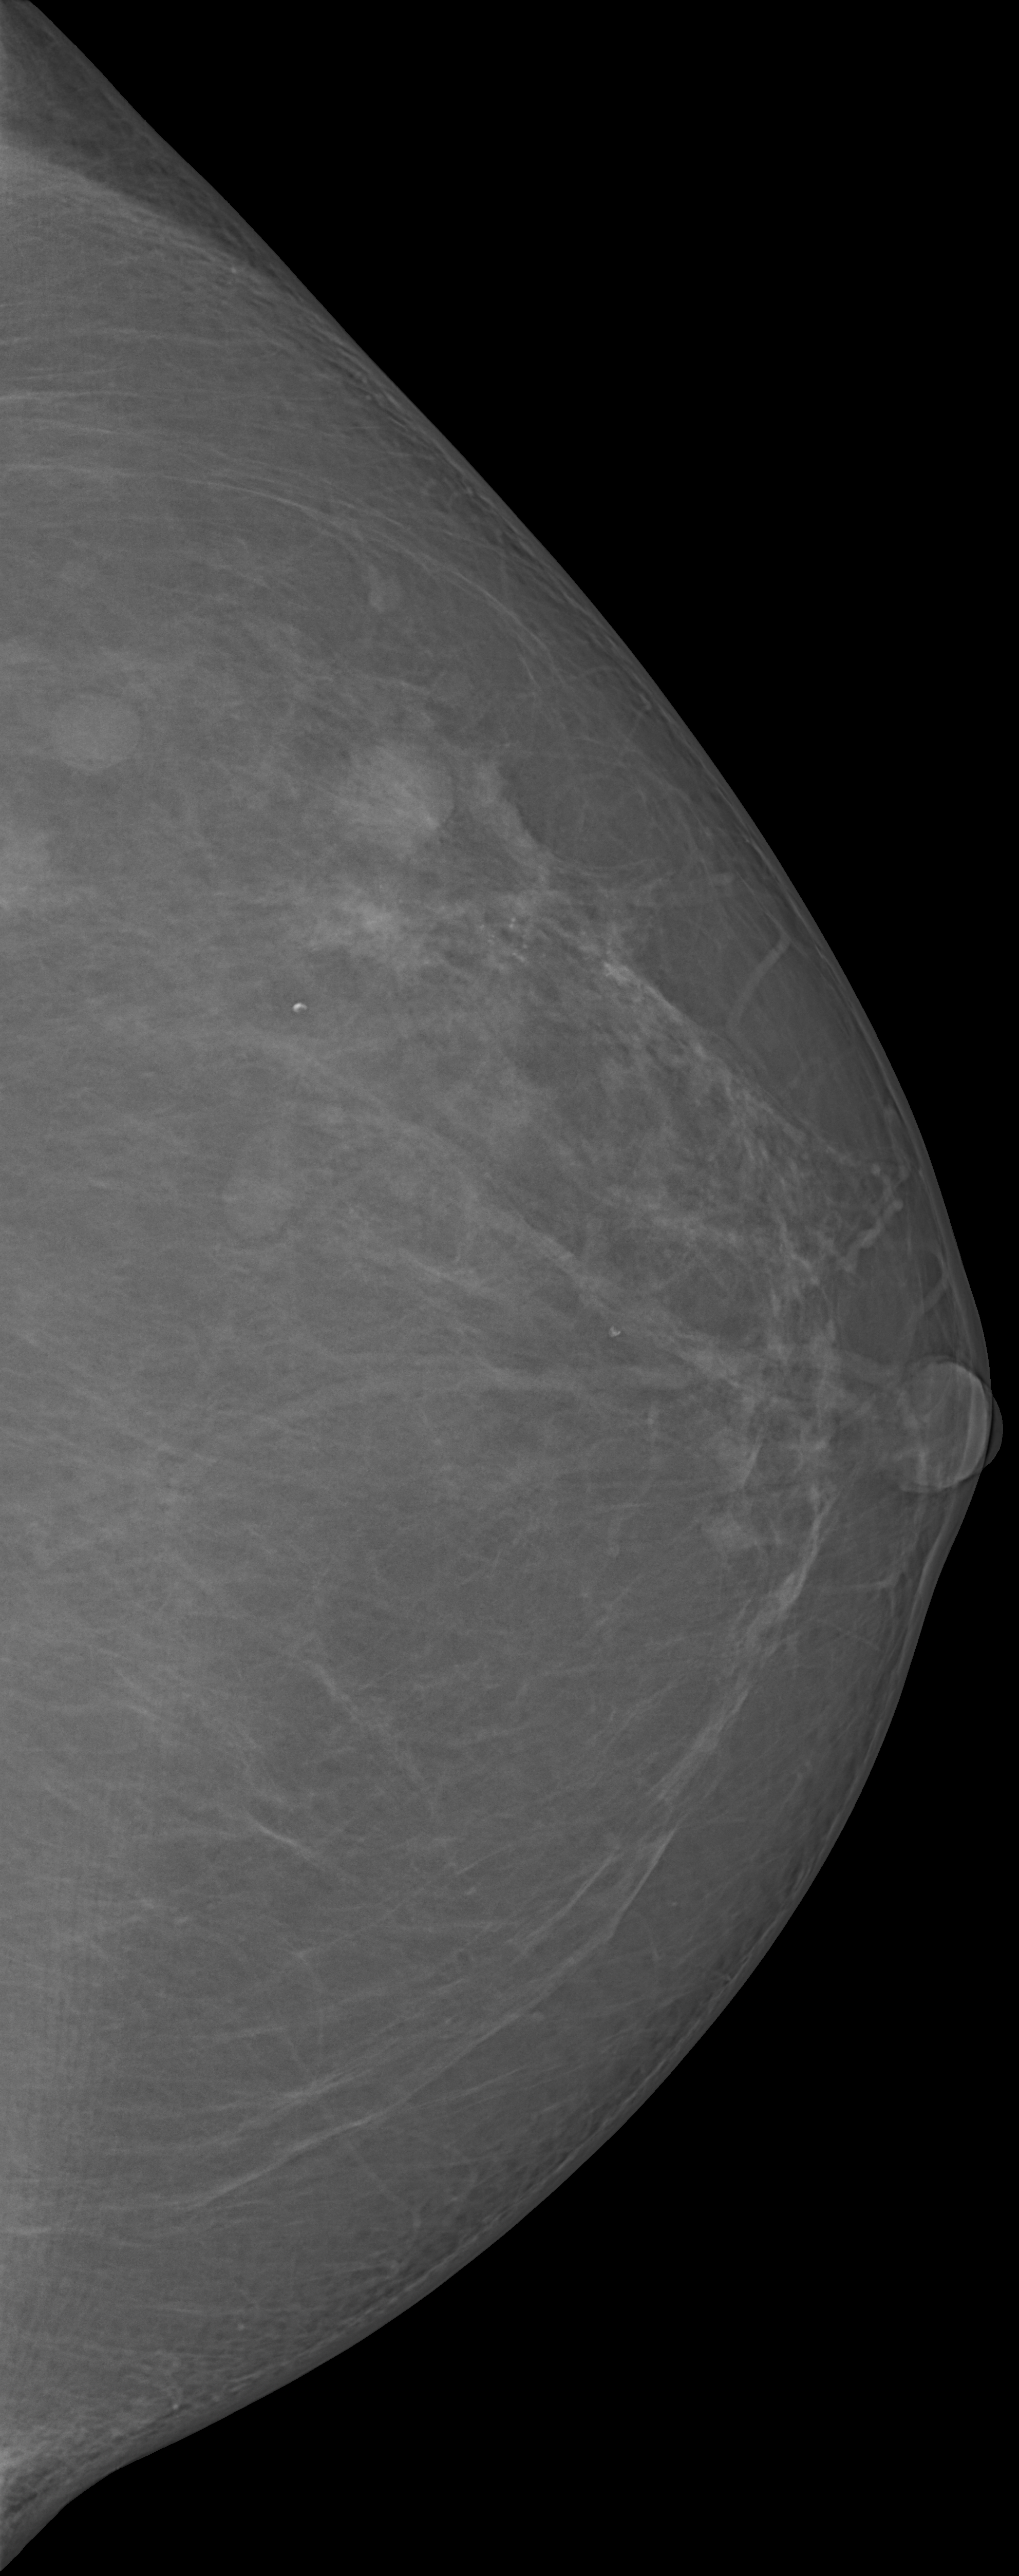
Examination: mammography. Left breast, CC view.
Mammography unit: Philips.
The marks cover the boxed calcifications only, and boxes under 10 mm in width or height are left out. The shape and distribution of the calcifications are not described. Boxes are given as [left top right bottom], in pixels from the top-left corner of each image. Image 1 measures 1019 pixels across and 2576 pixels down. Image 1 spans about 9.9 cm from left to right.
Marked in image 1: calcifications, at [298 838 558 1009].
The box measures about 25 x 17 mm (width x height).
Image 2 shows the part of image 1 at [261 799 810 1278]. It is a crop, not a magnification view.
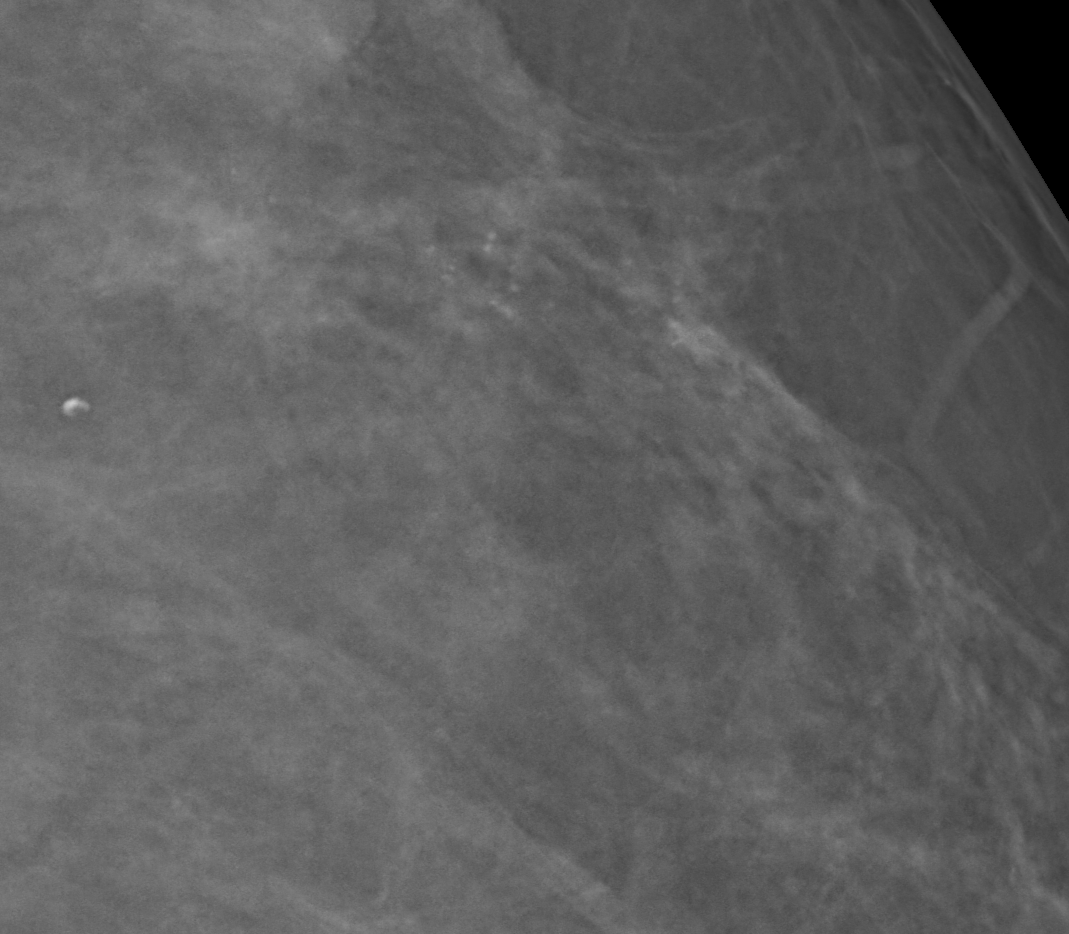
The marked calcifications lie within [72 76 579 409] in image 2.